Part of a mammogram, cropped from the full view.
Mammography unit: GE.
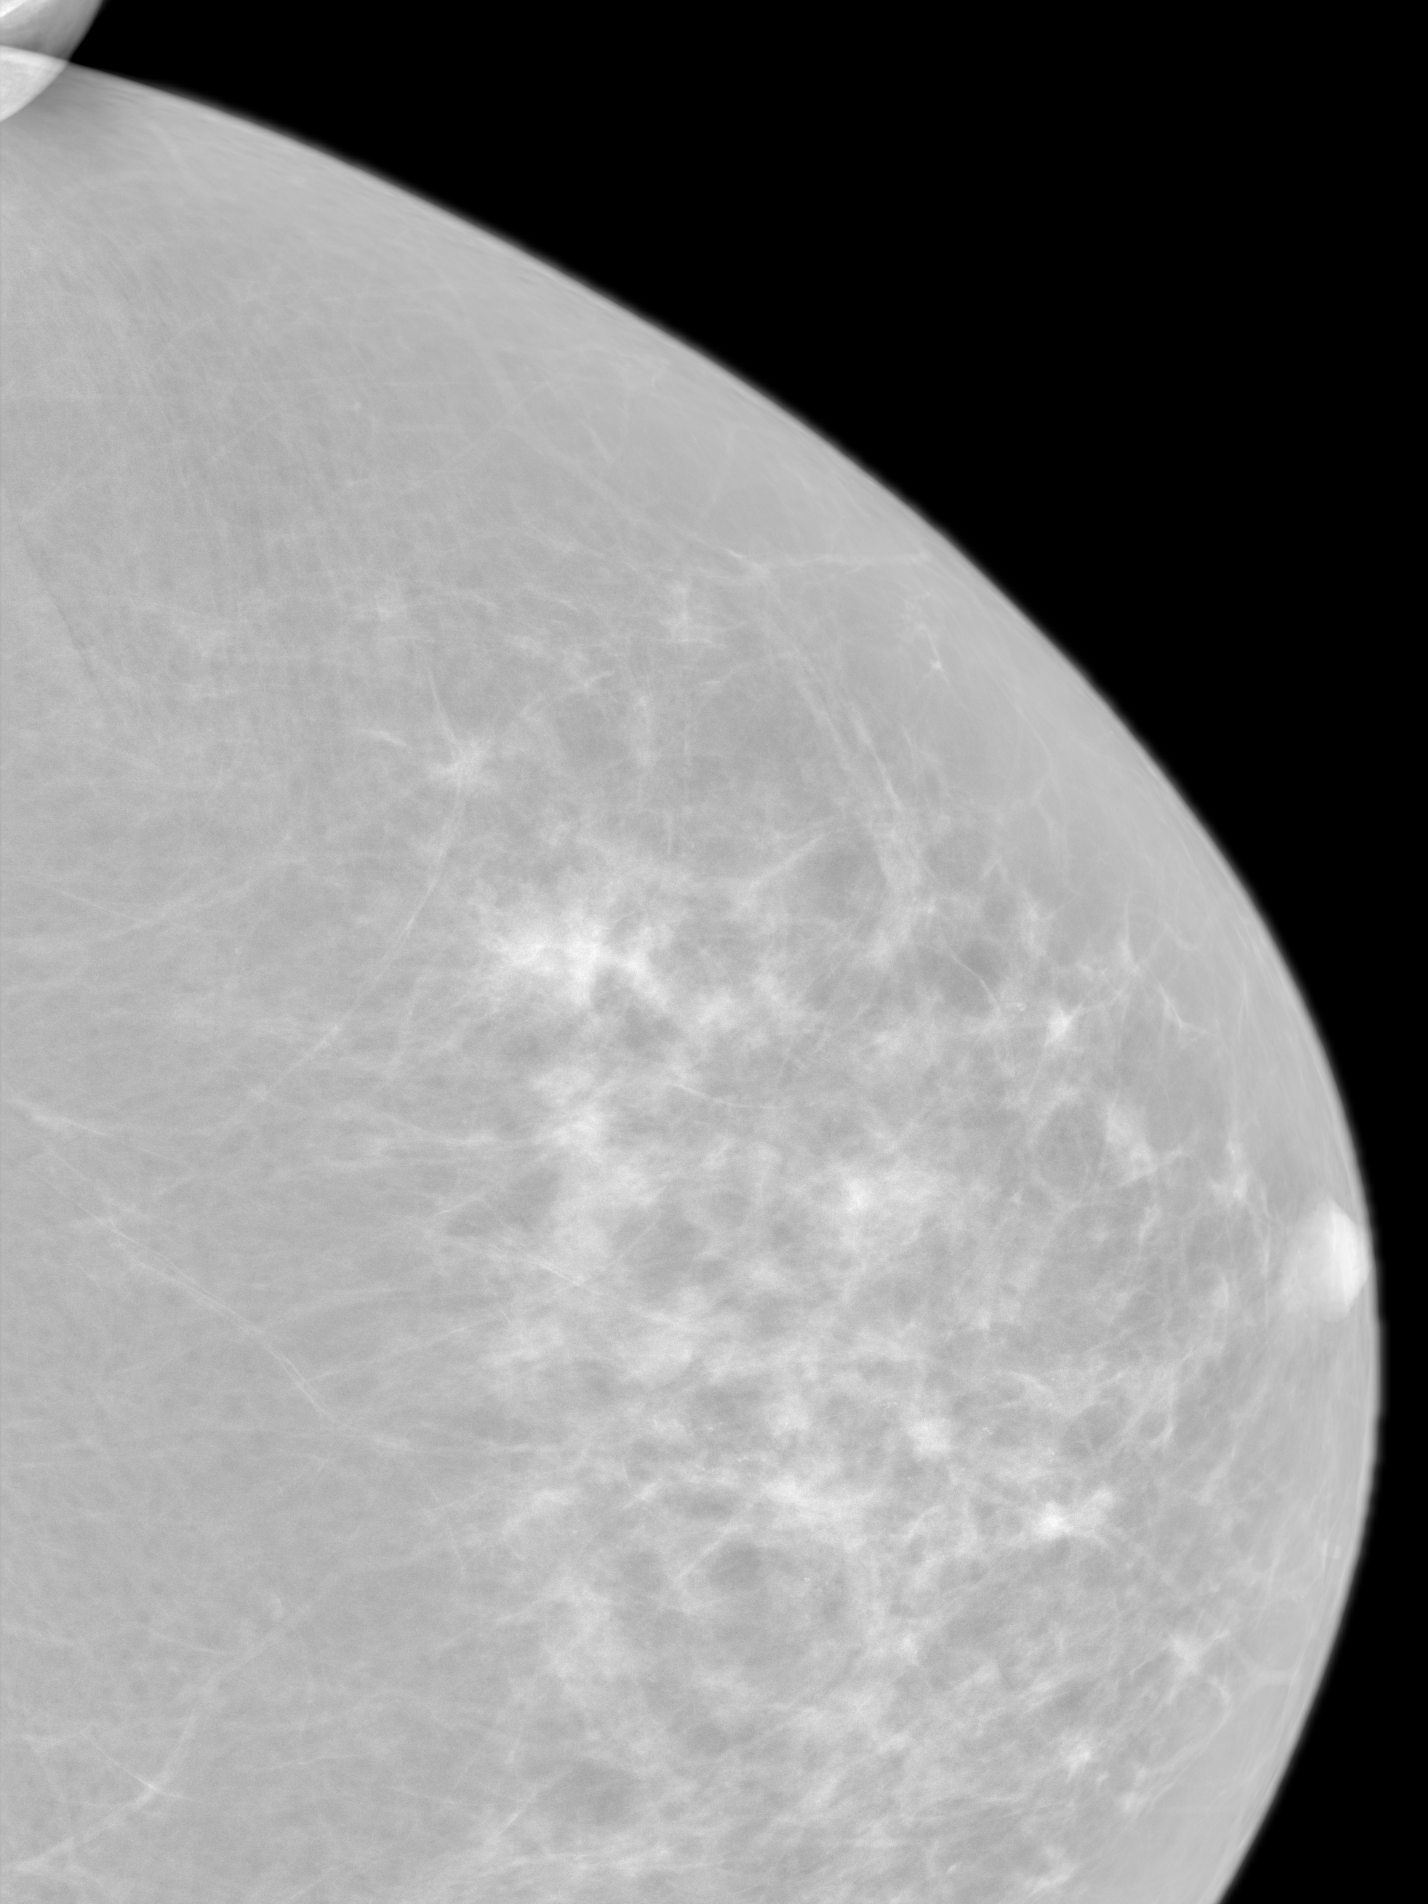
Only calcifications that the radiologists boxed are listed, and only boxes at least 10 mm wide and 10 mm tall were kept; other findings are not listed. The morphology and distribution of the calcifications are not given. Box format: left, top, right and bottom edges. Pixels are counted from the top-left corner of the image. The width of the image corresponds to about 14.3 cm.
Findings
The radiologists marked calcifications: (left=551, top=1347, right=1101, bottom=1656).
Size of the box: about 55 x 31 mm (width x height).